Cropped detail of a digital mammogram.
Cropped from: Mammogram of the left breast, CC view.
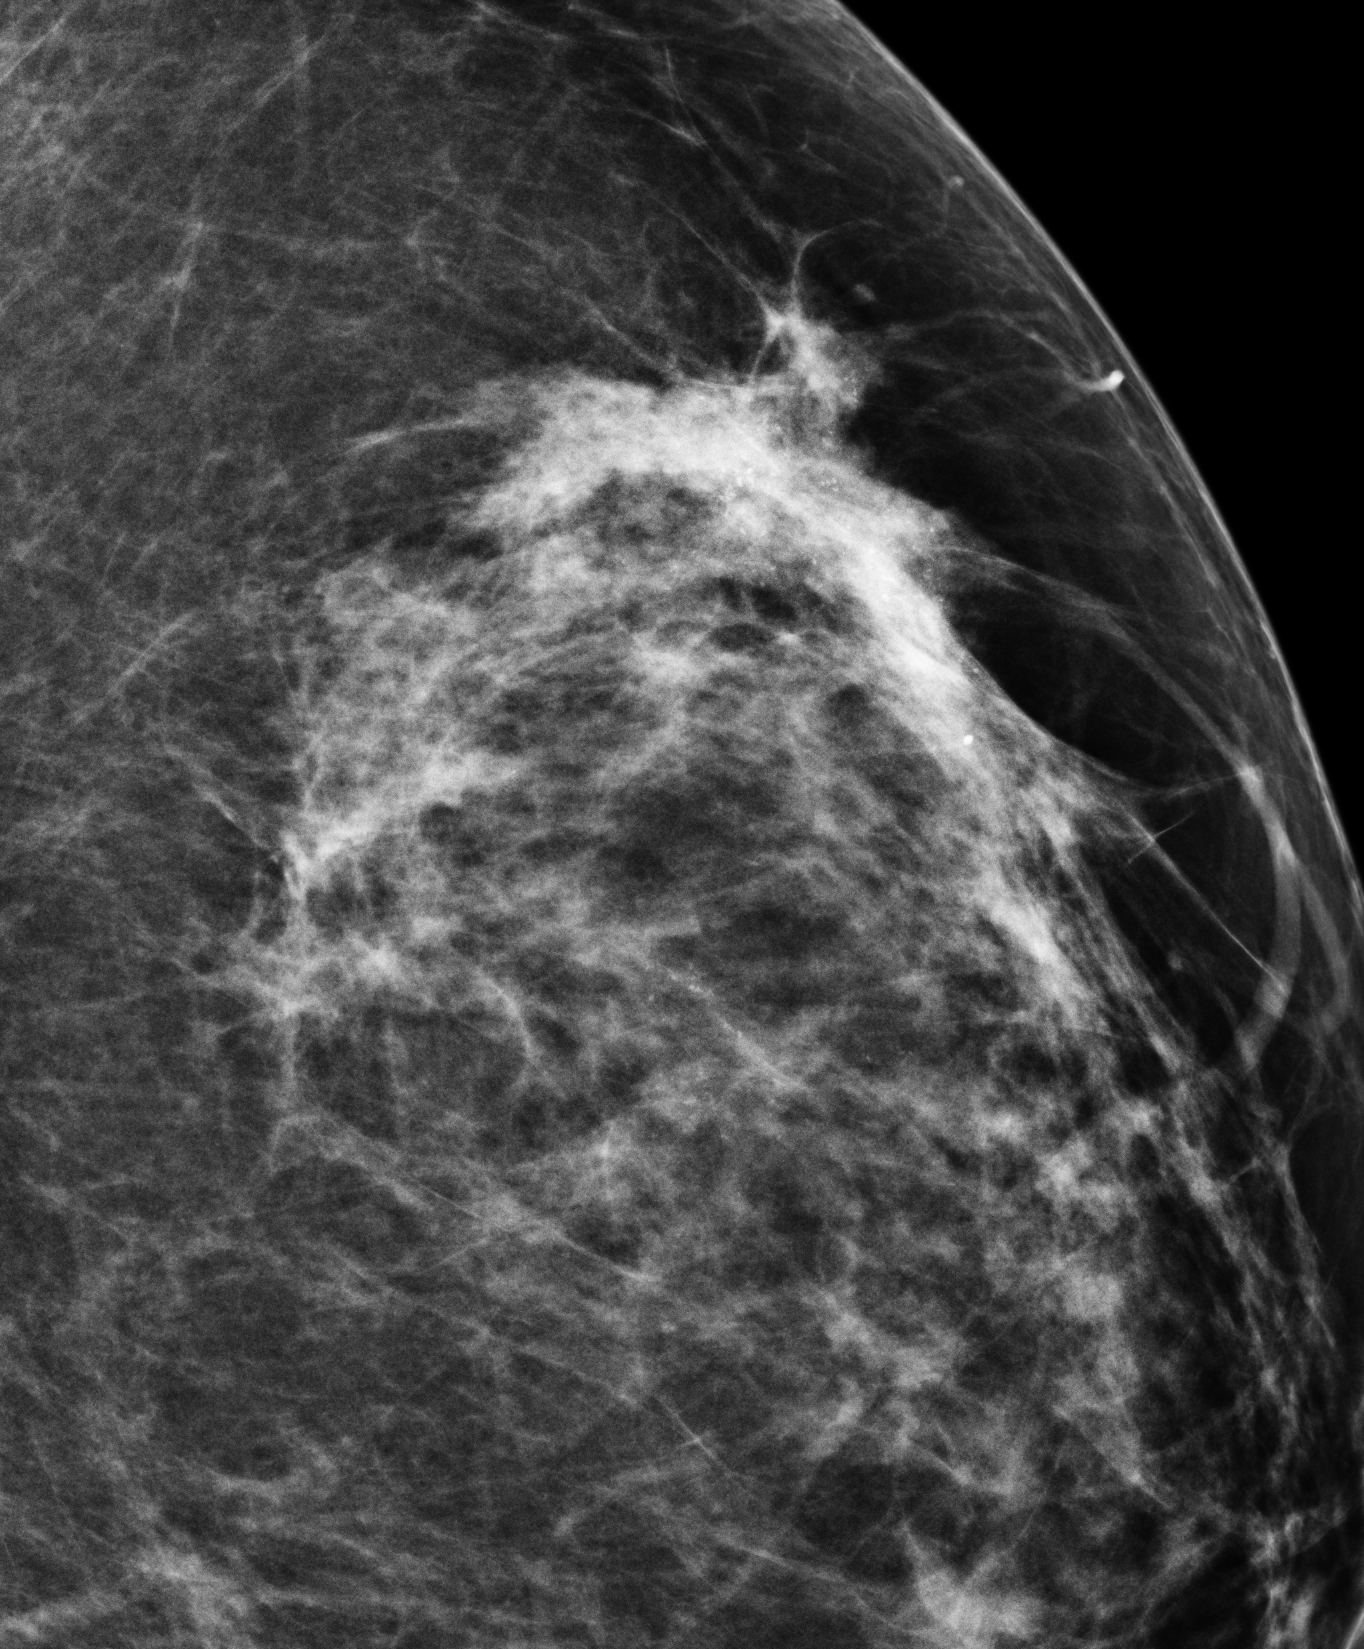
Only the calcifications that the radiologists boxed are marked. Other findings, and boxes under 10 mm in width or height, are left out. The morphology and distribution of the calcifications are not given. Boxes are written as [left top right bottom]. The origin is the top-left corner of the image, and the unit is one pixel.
Marked: calcifications, at [548 323 981 721] and [616 946 795 1149].